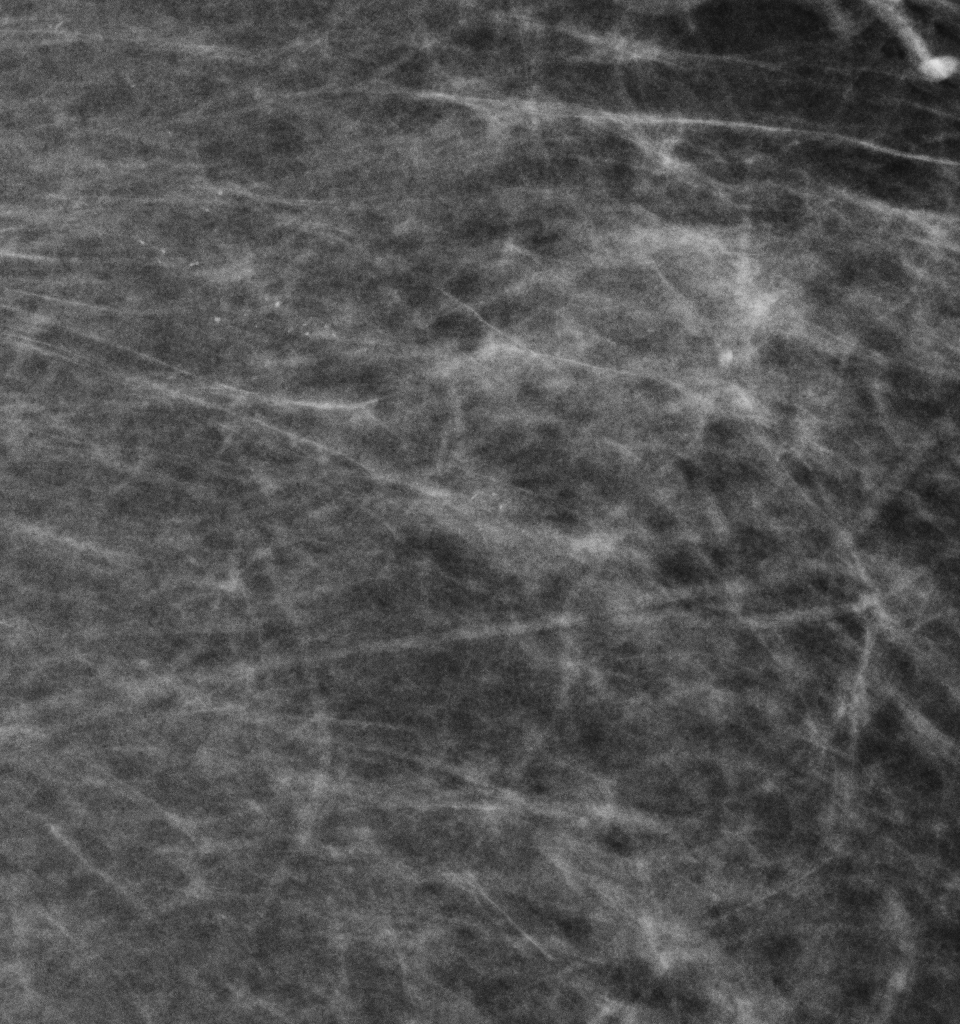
Close-up crop from a mammogram.
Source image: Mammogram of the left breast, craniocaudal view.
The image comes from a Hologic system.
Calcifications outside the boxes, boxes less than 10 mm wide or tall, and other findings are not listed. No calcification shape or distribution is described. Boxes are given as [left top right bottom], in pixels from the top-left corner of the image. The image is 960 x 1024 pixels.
Marked microcalcifications: [112 209 375 388]